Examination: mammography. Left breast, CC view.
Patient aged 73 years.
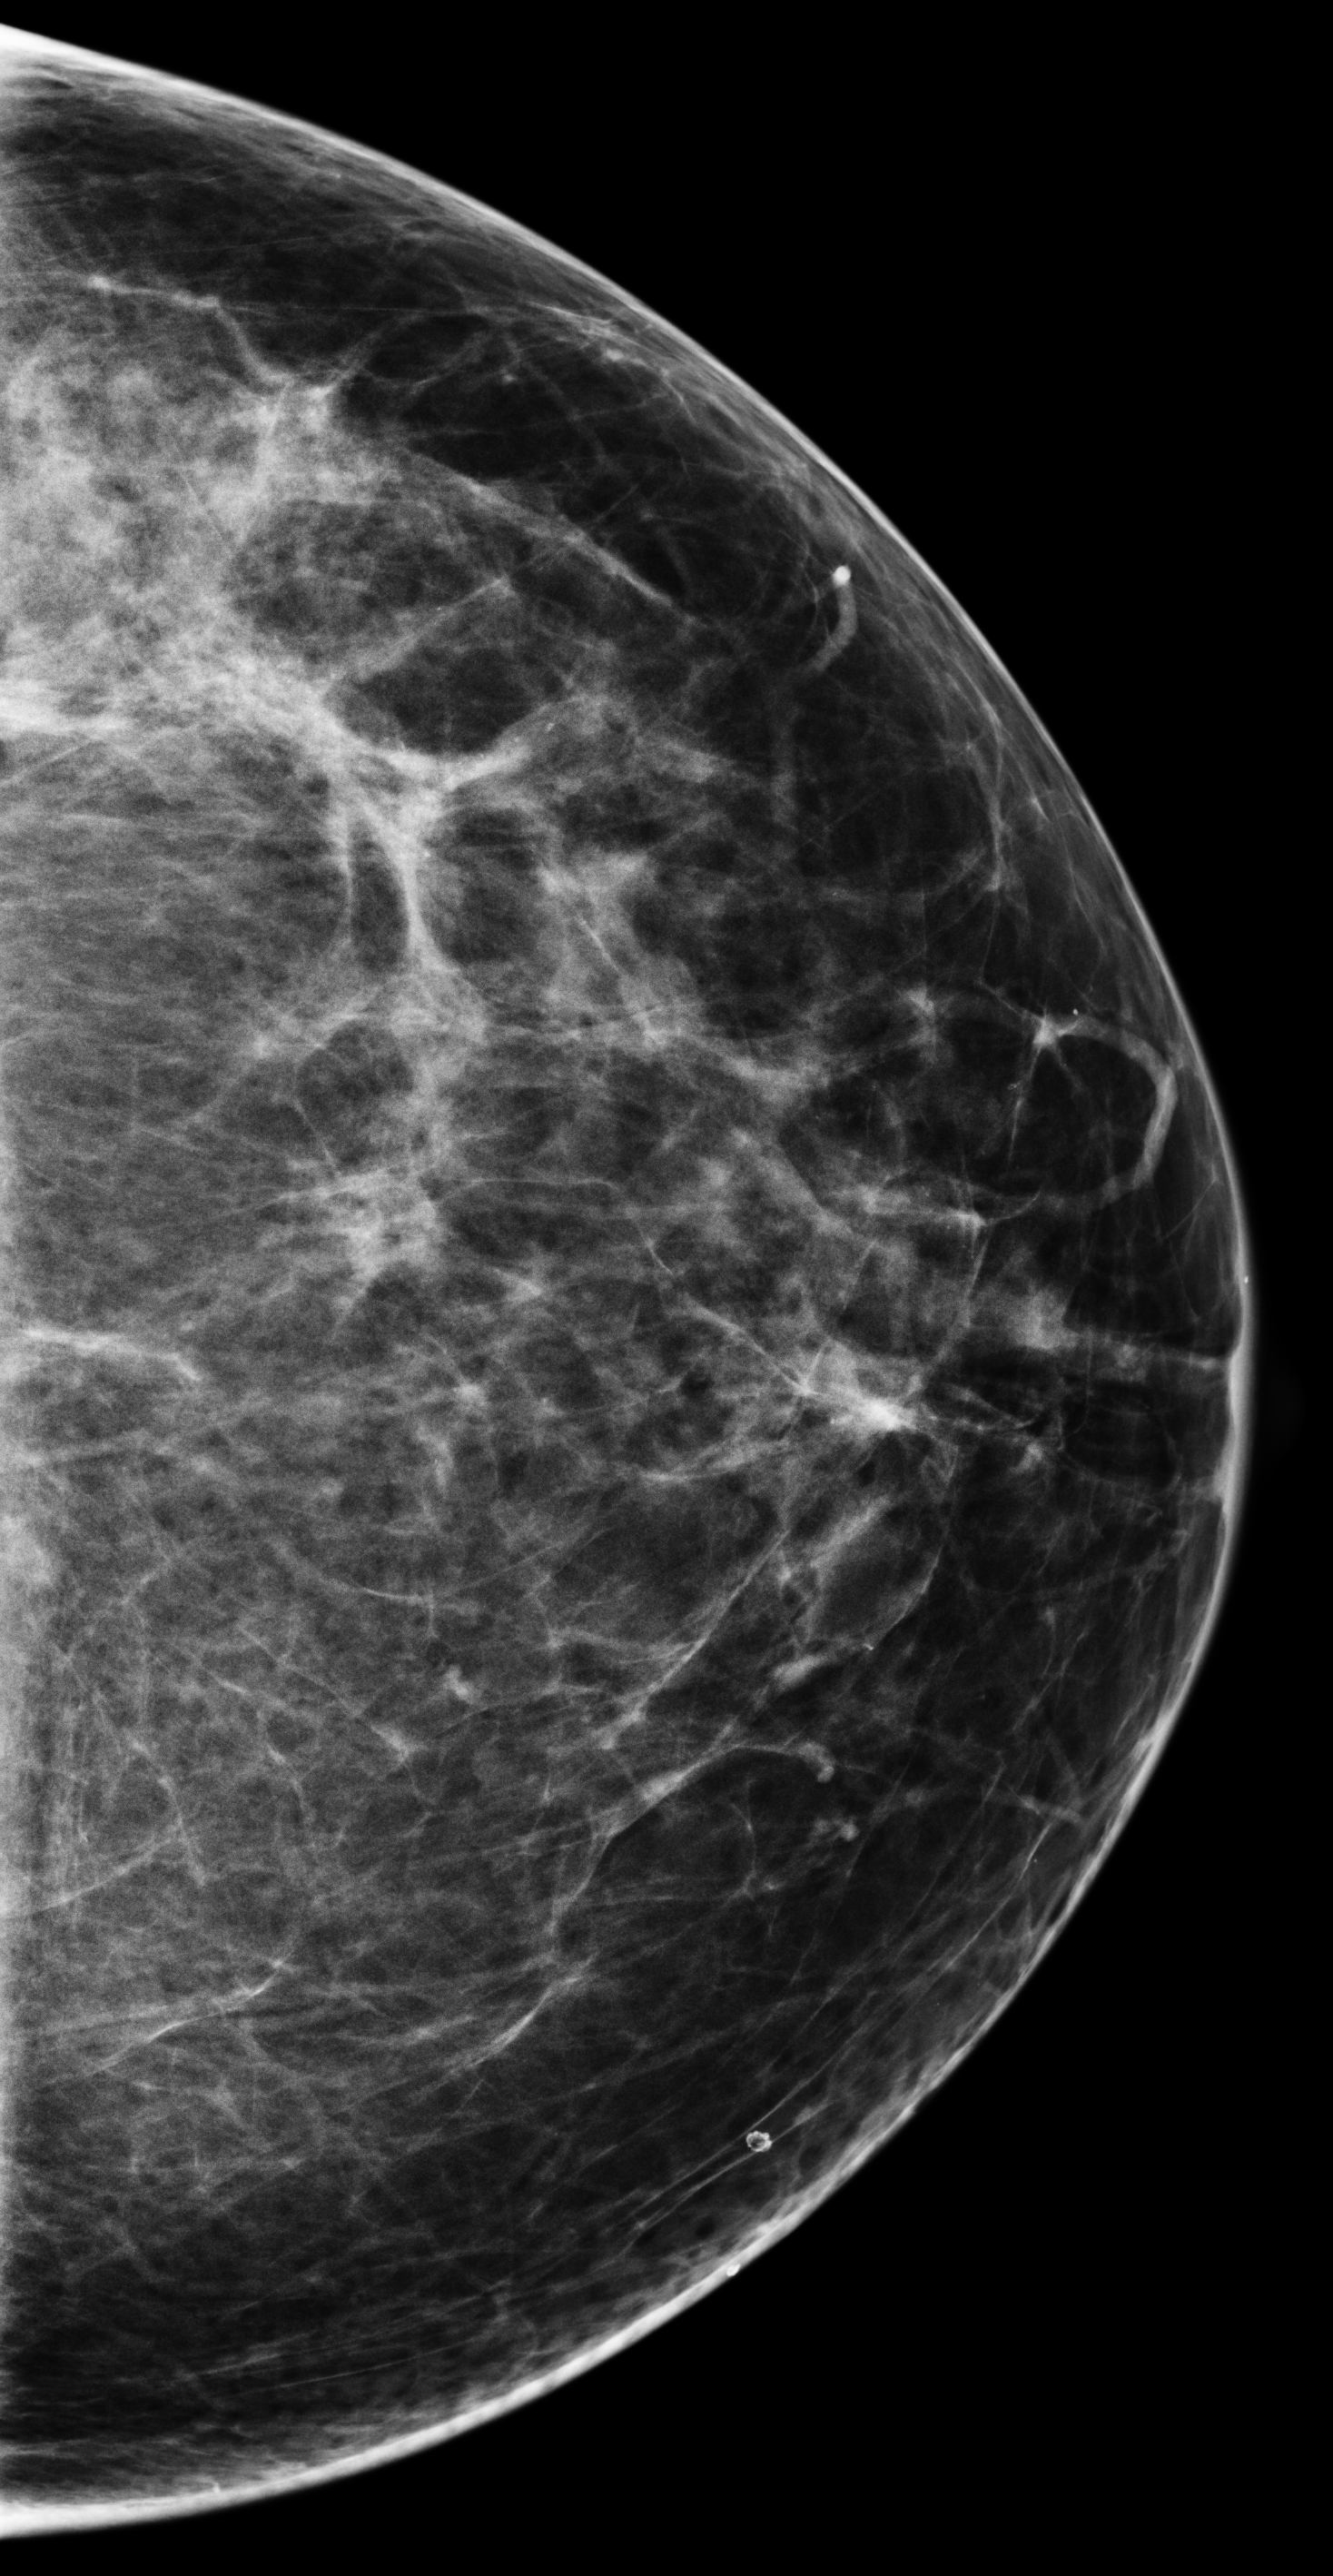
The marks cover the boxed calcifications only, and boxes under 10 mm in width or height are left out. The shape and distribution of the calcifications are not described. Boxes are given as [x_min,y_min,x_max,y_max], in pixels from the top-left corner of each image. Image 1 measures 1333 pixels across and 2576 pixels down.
Marked in image 1: calcifications, at [397,683,577,862] and [871,1120,1066,1341].
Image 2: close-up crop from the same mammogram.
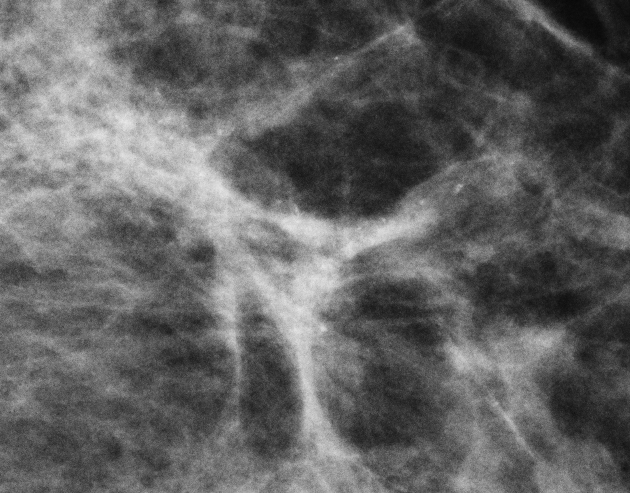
Marked in image 2: calcifications, at [290,140,488,337].
Image 2 contains the first of the boxes listed for image 1.
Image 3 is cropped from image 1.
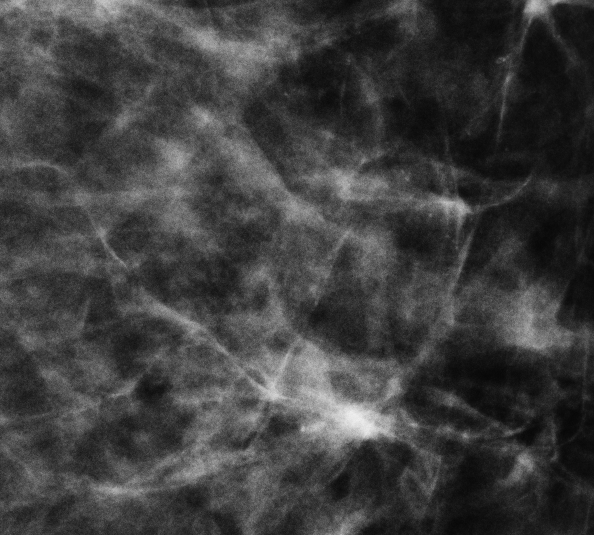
In image 3, the box around the marked calcifications lies at [345,97,560,340].
Image 3 contains the second of the boxes listed for image 1.